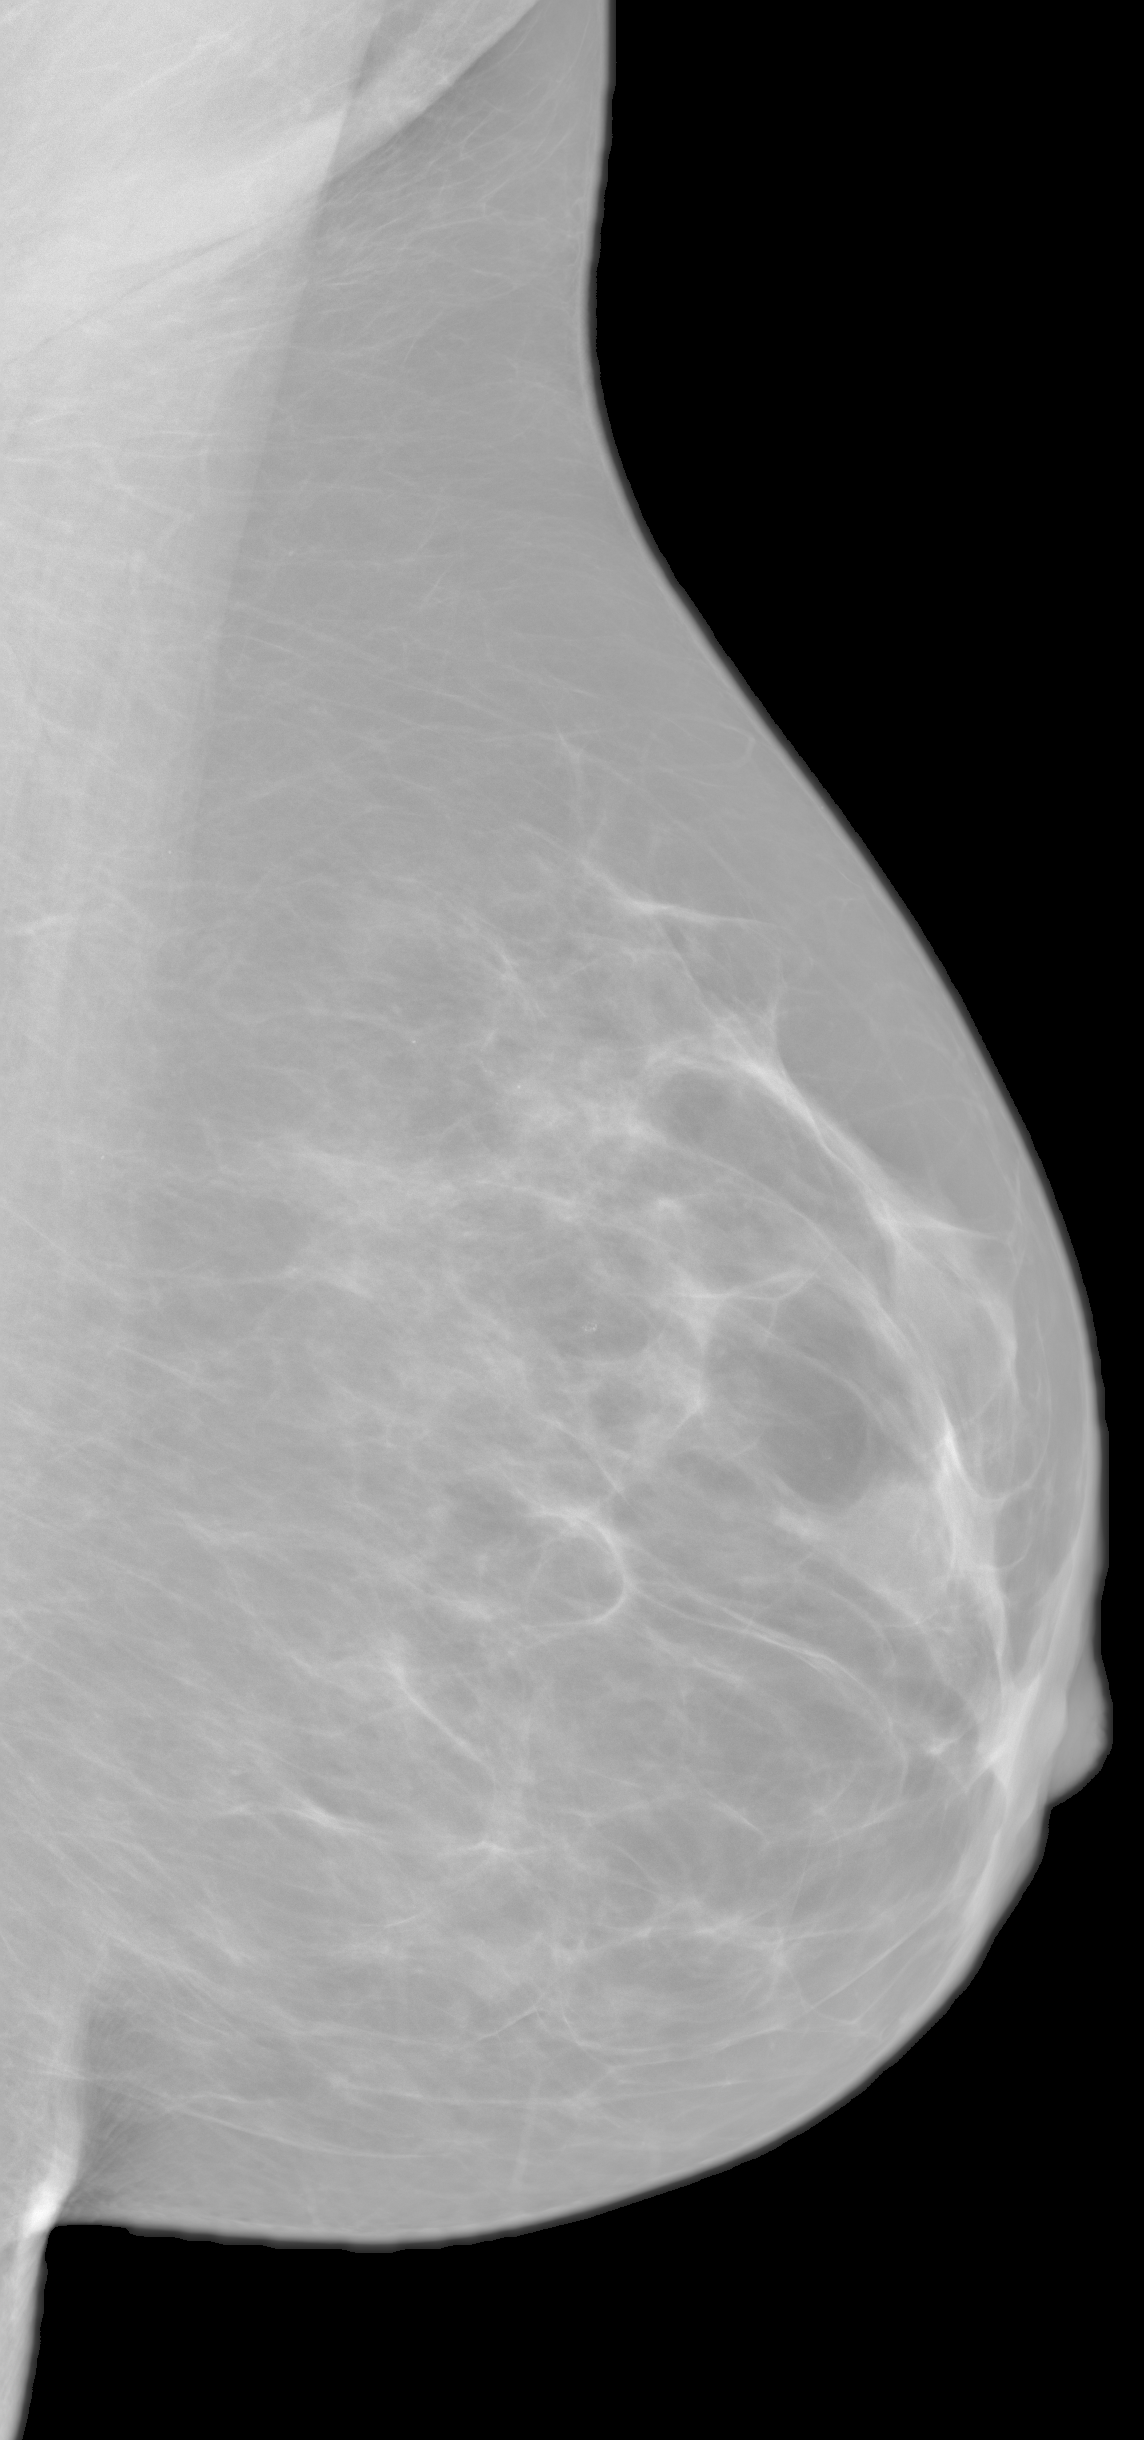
Digital mammography, left breast, mediolateral oblique (MLO) projection.
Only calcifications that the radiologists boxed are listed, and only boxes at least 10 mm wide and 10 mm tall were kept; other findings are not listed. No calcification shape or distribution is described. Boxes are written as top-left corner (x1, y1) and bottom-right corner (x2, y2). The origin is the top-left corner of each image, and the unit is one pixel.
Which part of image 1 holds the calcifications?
Microcalcifications are marked in image 1 (one box): {"x1": 374, "y1": 991, "x2": 646, "y2": 1149}.
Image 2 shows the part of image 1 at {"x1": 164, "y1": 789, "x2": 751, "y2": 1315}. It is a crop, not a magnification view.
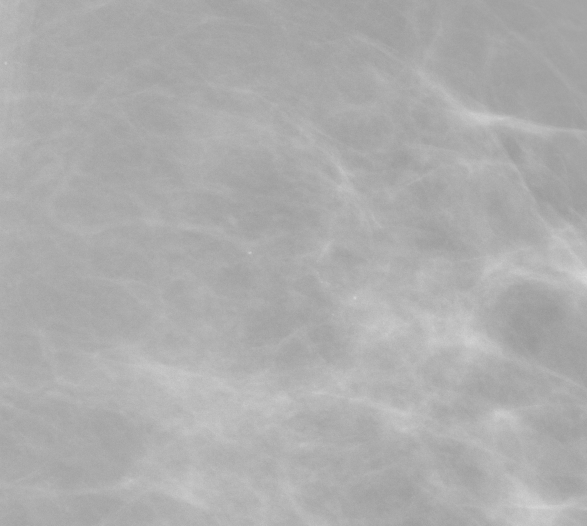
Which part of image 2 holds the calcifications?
Marked in image 2: microcalcifications, at {"x1": 210, "y1": 202, "x2": 482, "y2": 360}.